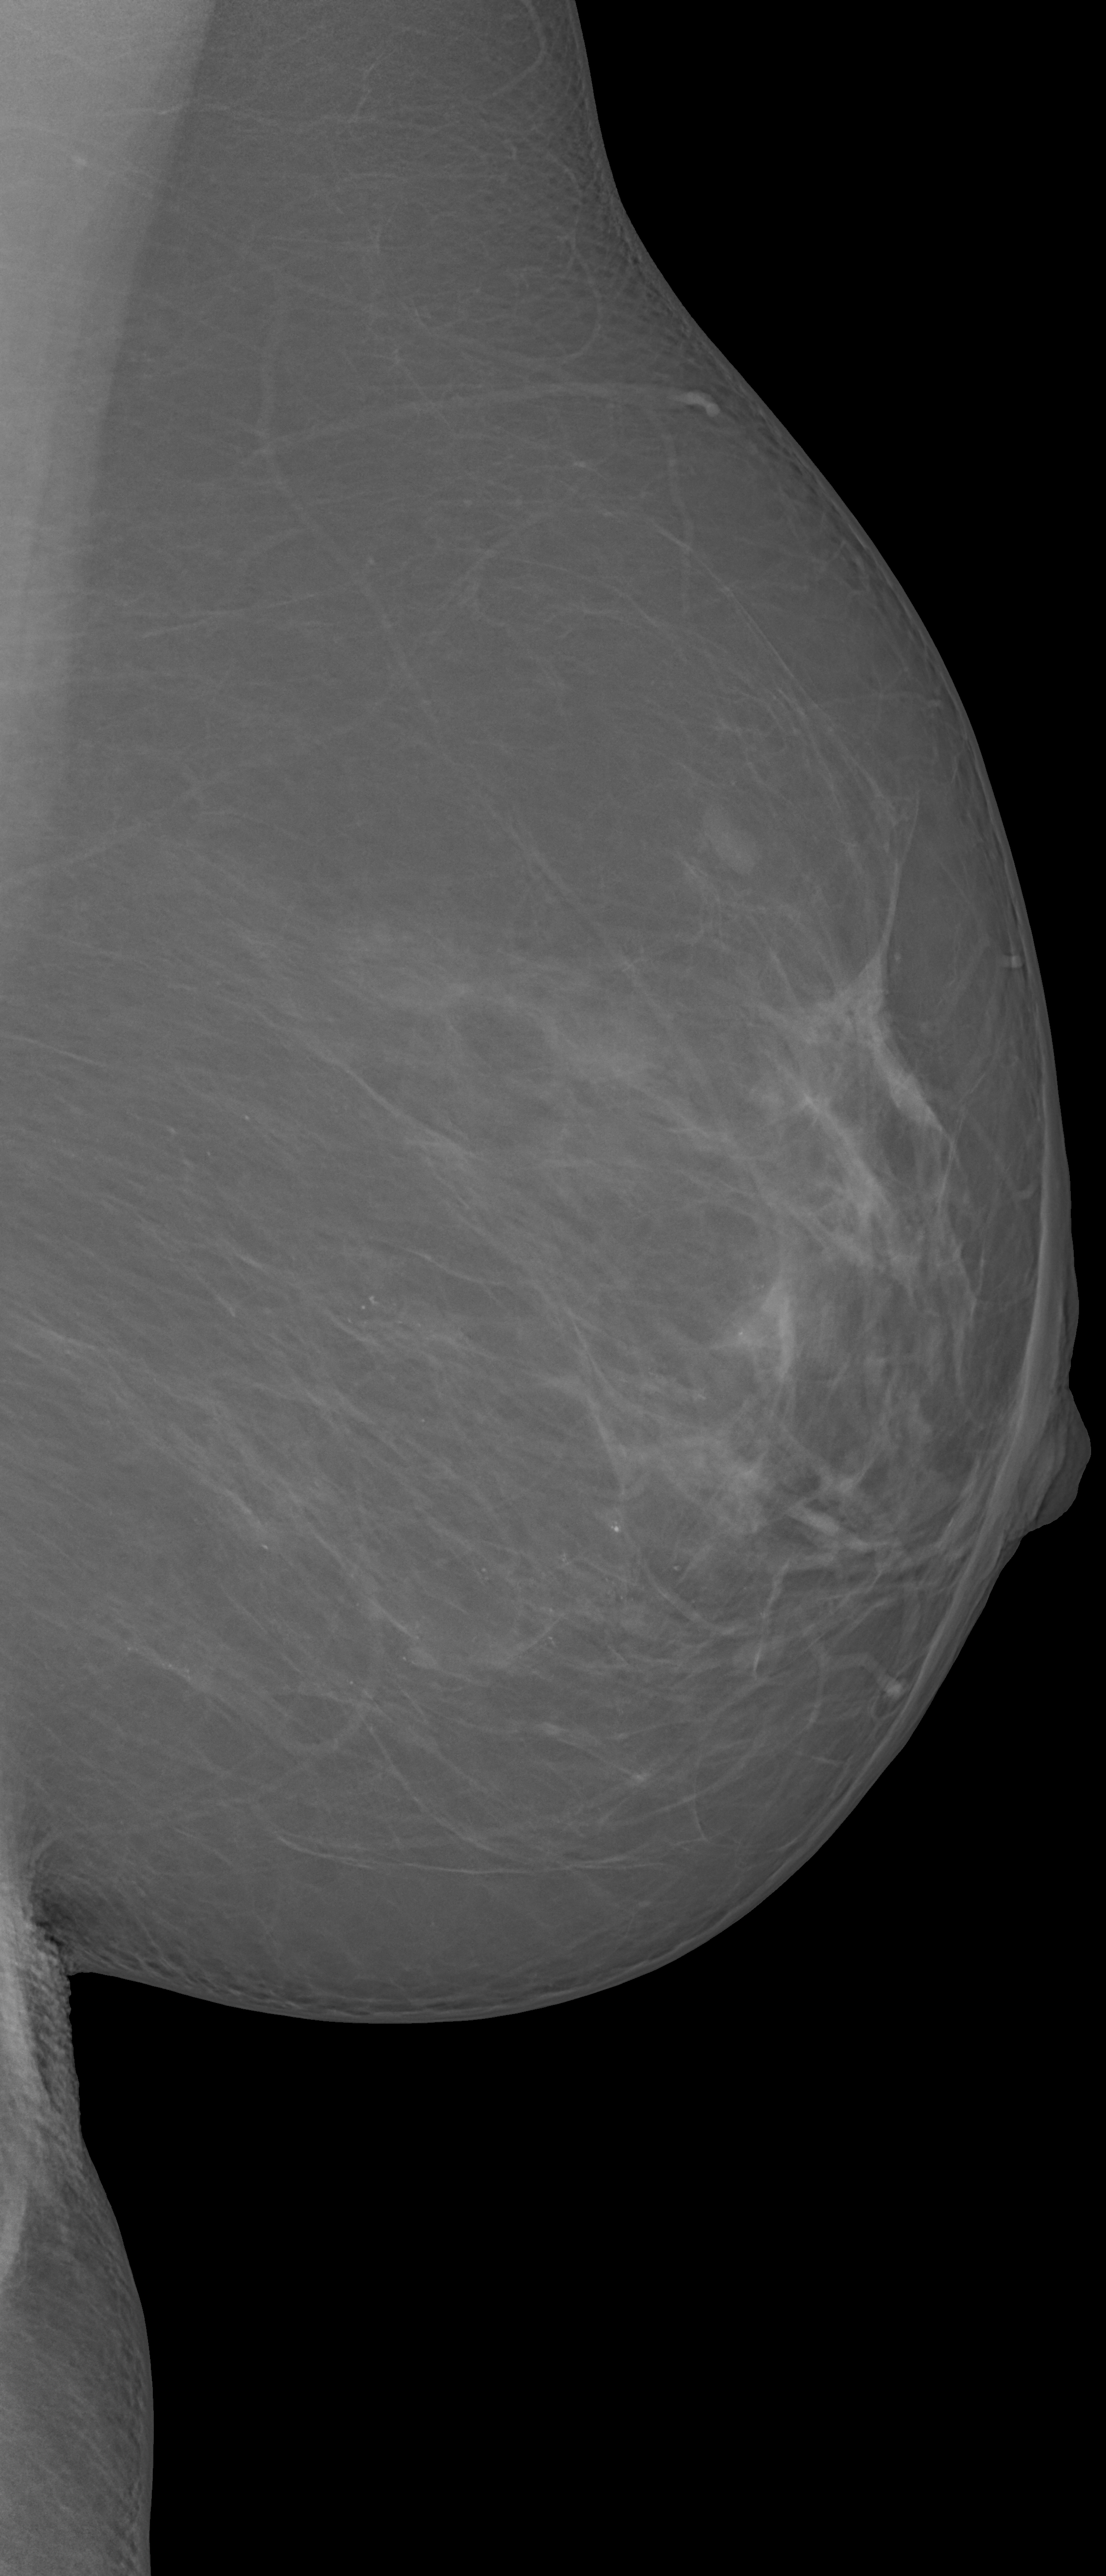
MLO view, left breast, digital mammogram.
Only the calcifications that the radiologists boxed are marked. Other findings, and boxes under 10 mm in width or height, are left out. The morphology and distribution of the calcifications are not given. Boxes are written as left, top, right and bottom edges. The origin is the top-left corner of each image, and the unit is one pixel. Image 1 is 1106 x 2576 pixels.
In image 1, one box marks microcalcifications, at (left=101, top=1292, right=753, bottom=1704).
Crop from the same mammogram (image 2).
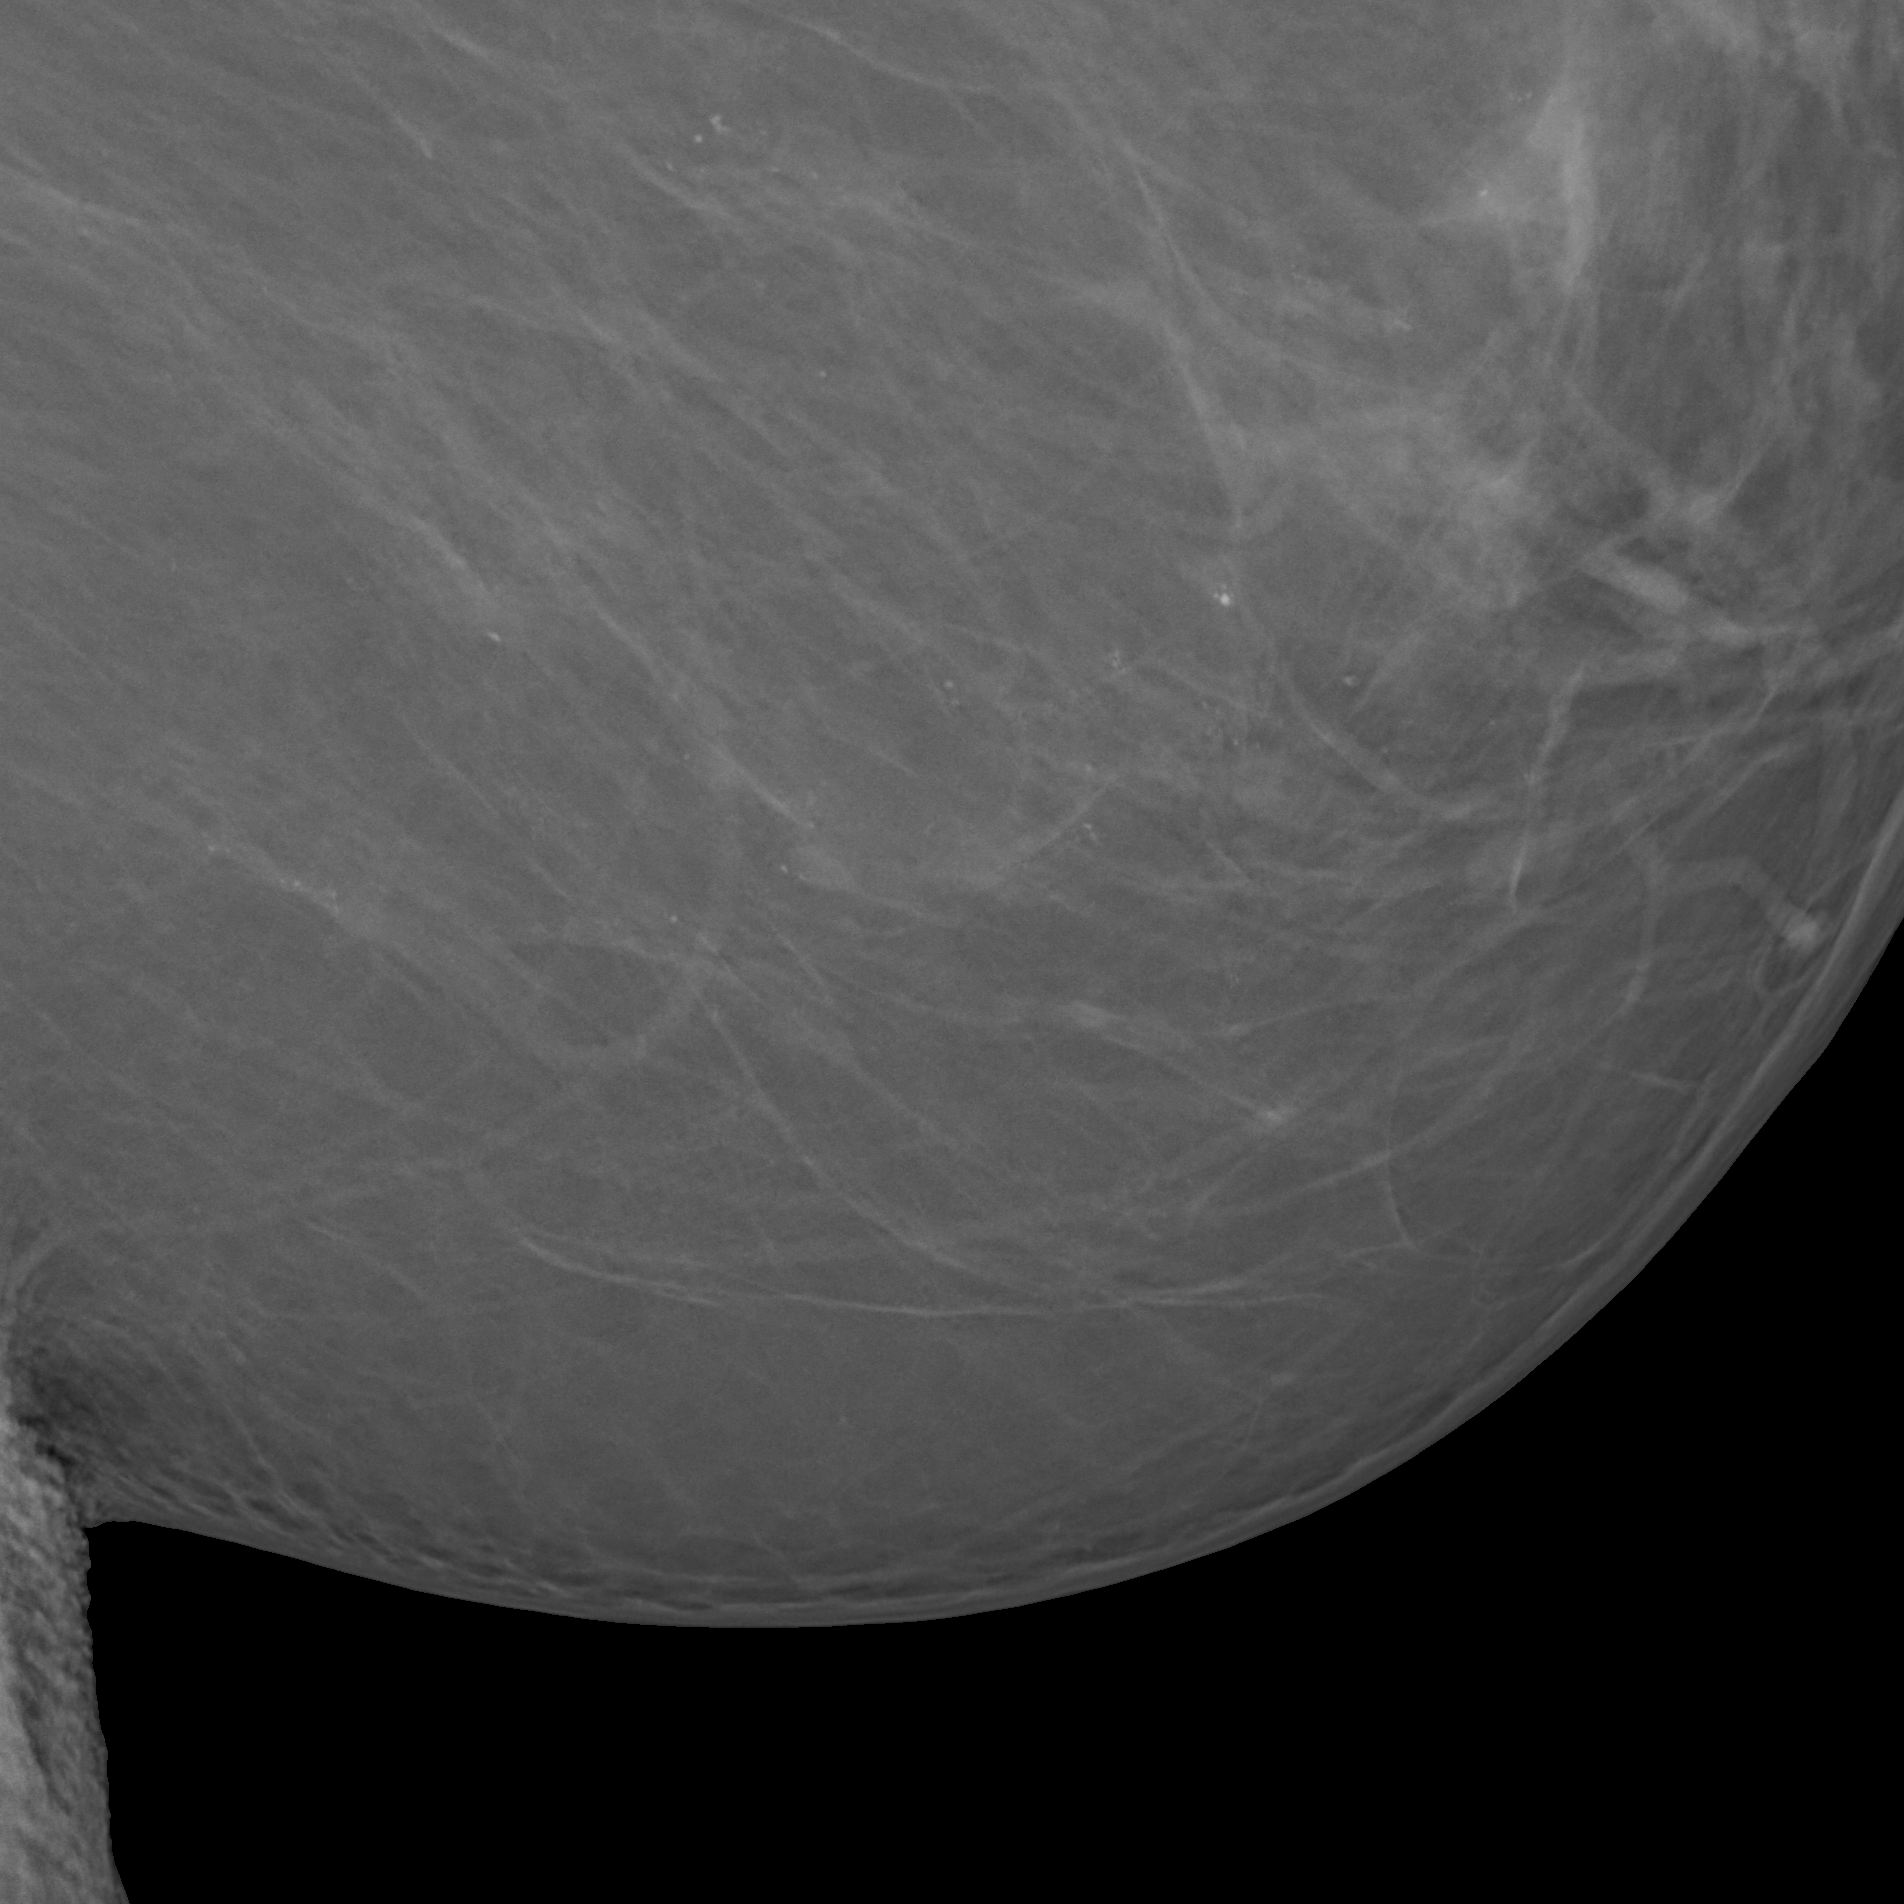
The marked calcifications lie within (left=154, top=107, right=1508, bottom=964) in image 2.